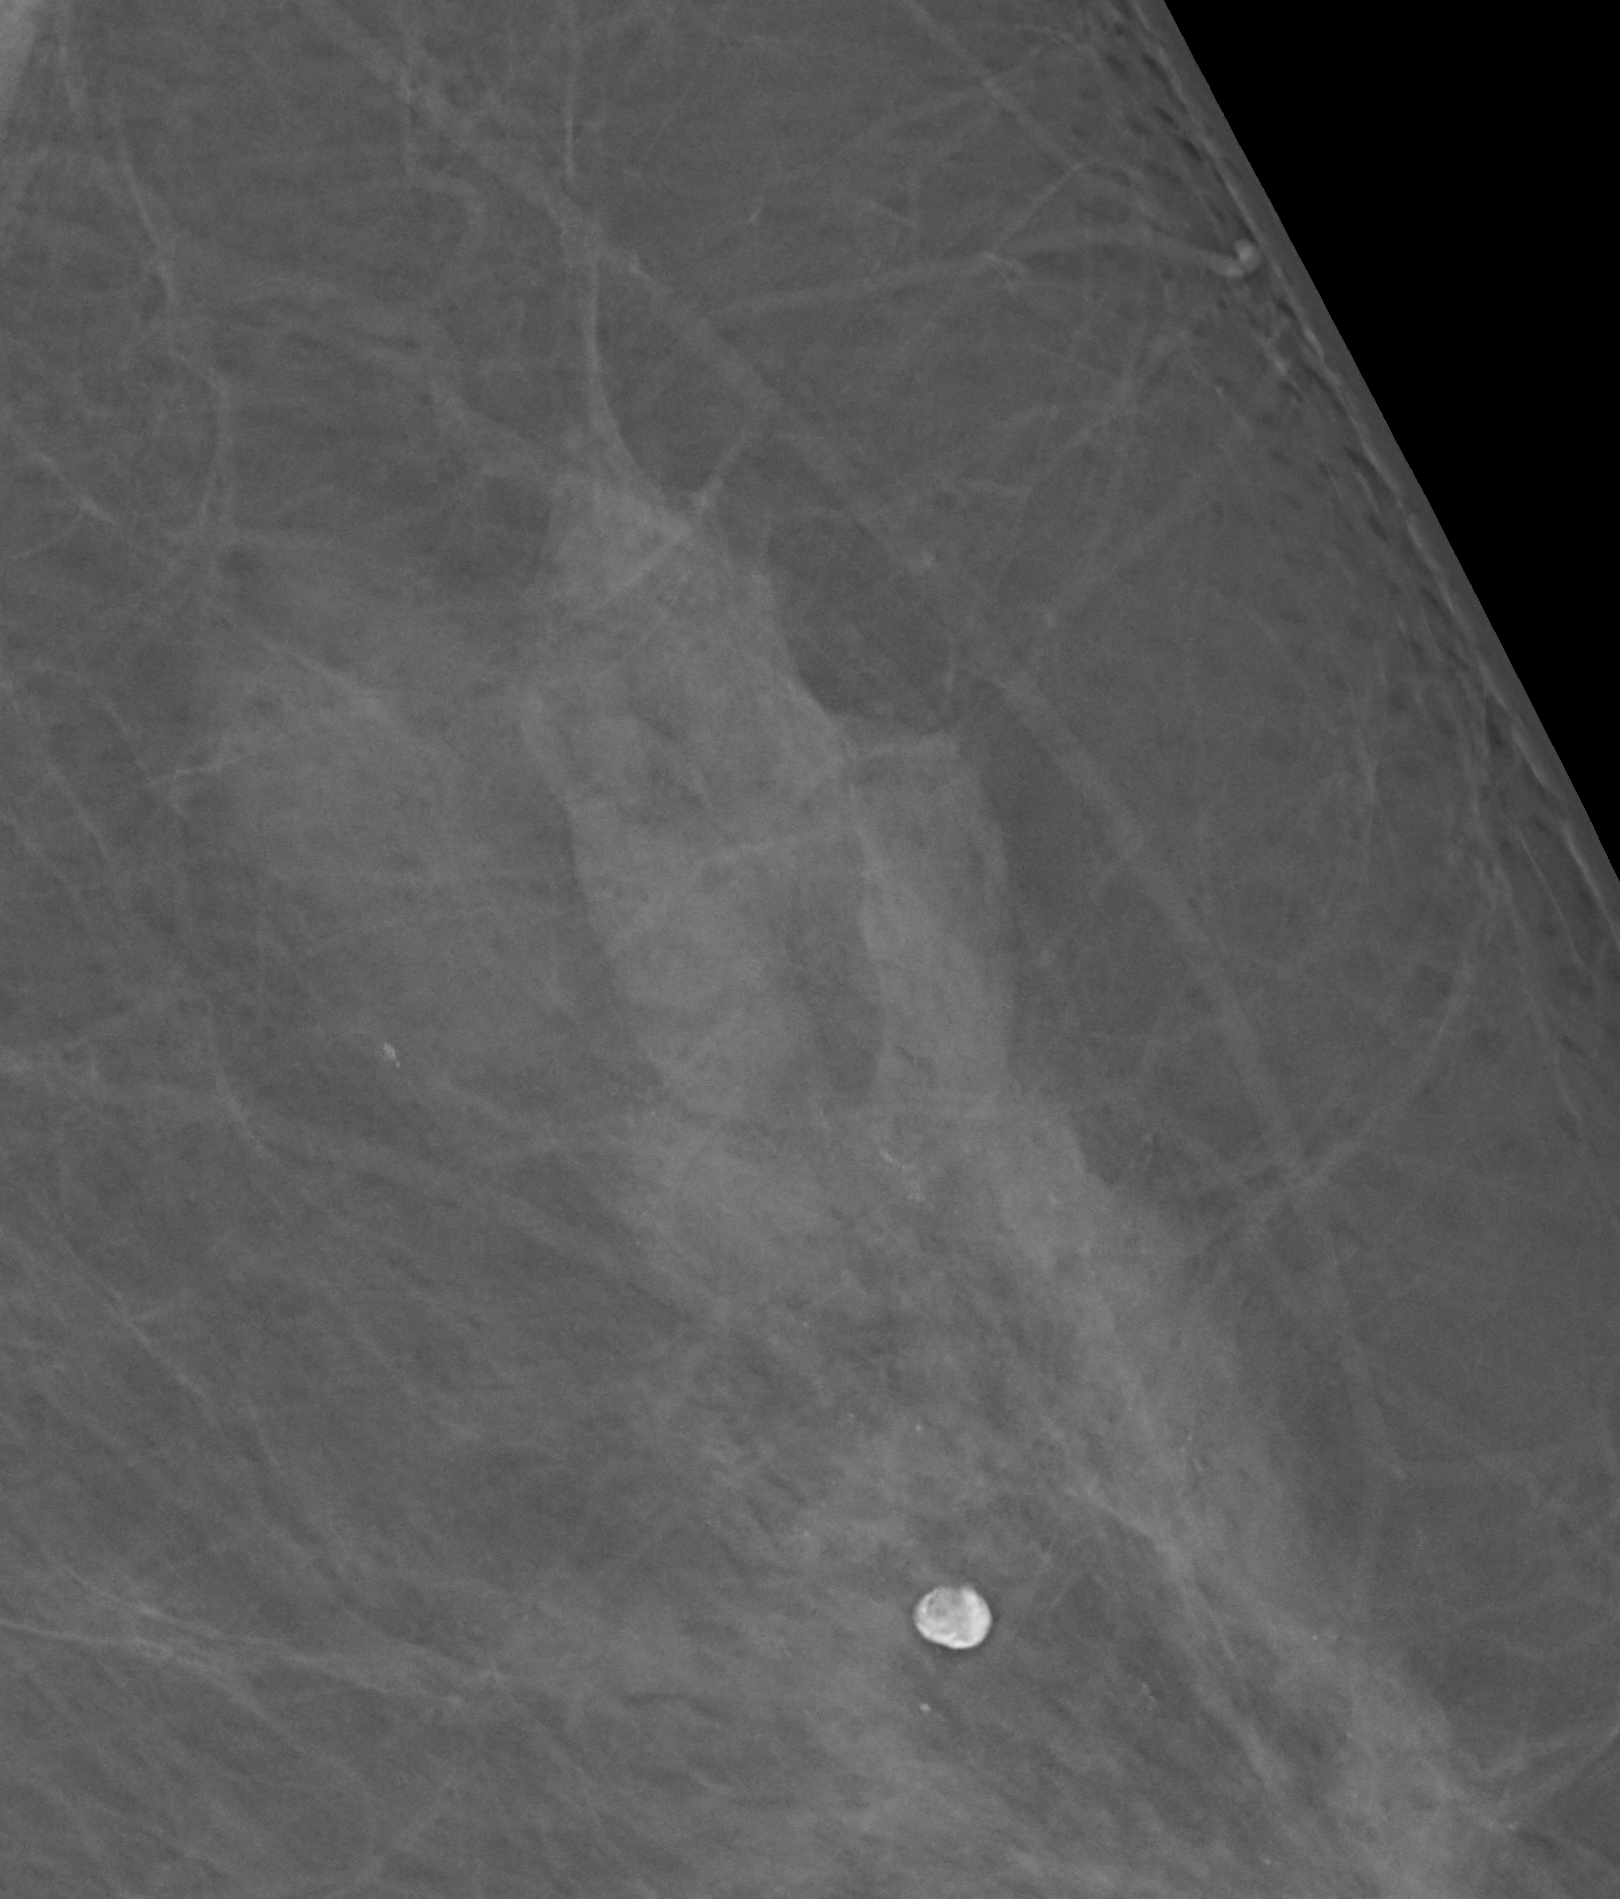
This image is cropped from a mammogram.
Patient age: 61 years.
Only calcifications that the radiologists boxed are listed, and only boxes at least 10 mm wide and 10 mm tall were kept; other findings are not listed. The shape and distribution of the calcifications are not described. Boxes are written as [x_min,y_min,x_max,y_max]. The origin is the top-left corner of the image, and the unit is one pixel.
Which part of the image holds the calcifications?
Marked: microcalcifications, at [817,1104,1253,1836].